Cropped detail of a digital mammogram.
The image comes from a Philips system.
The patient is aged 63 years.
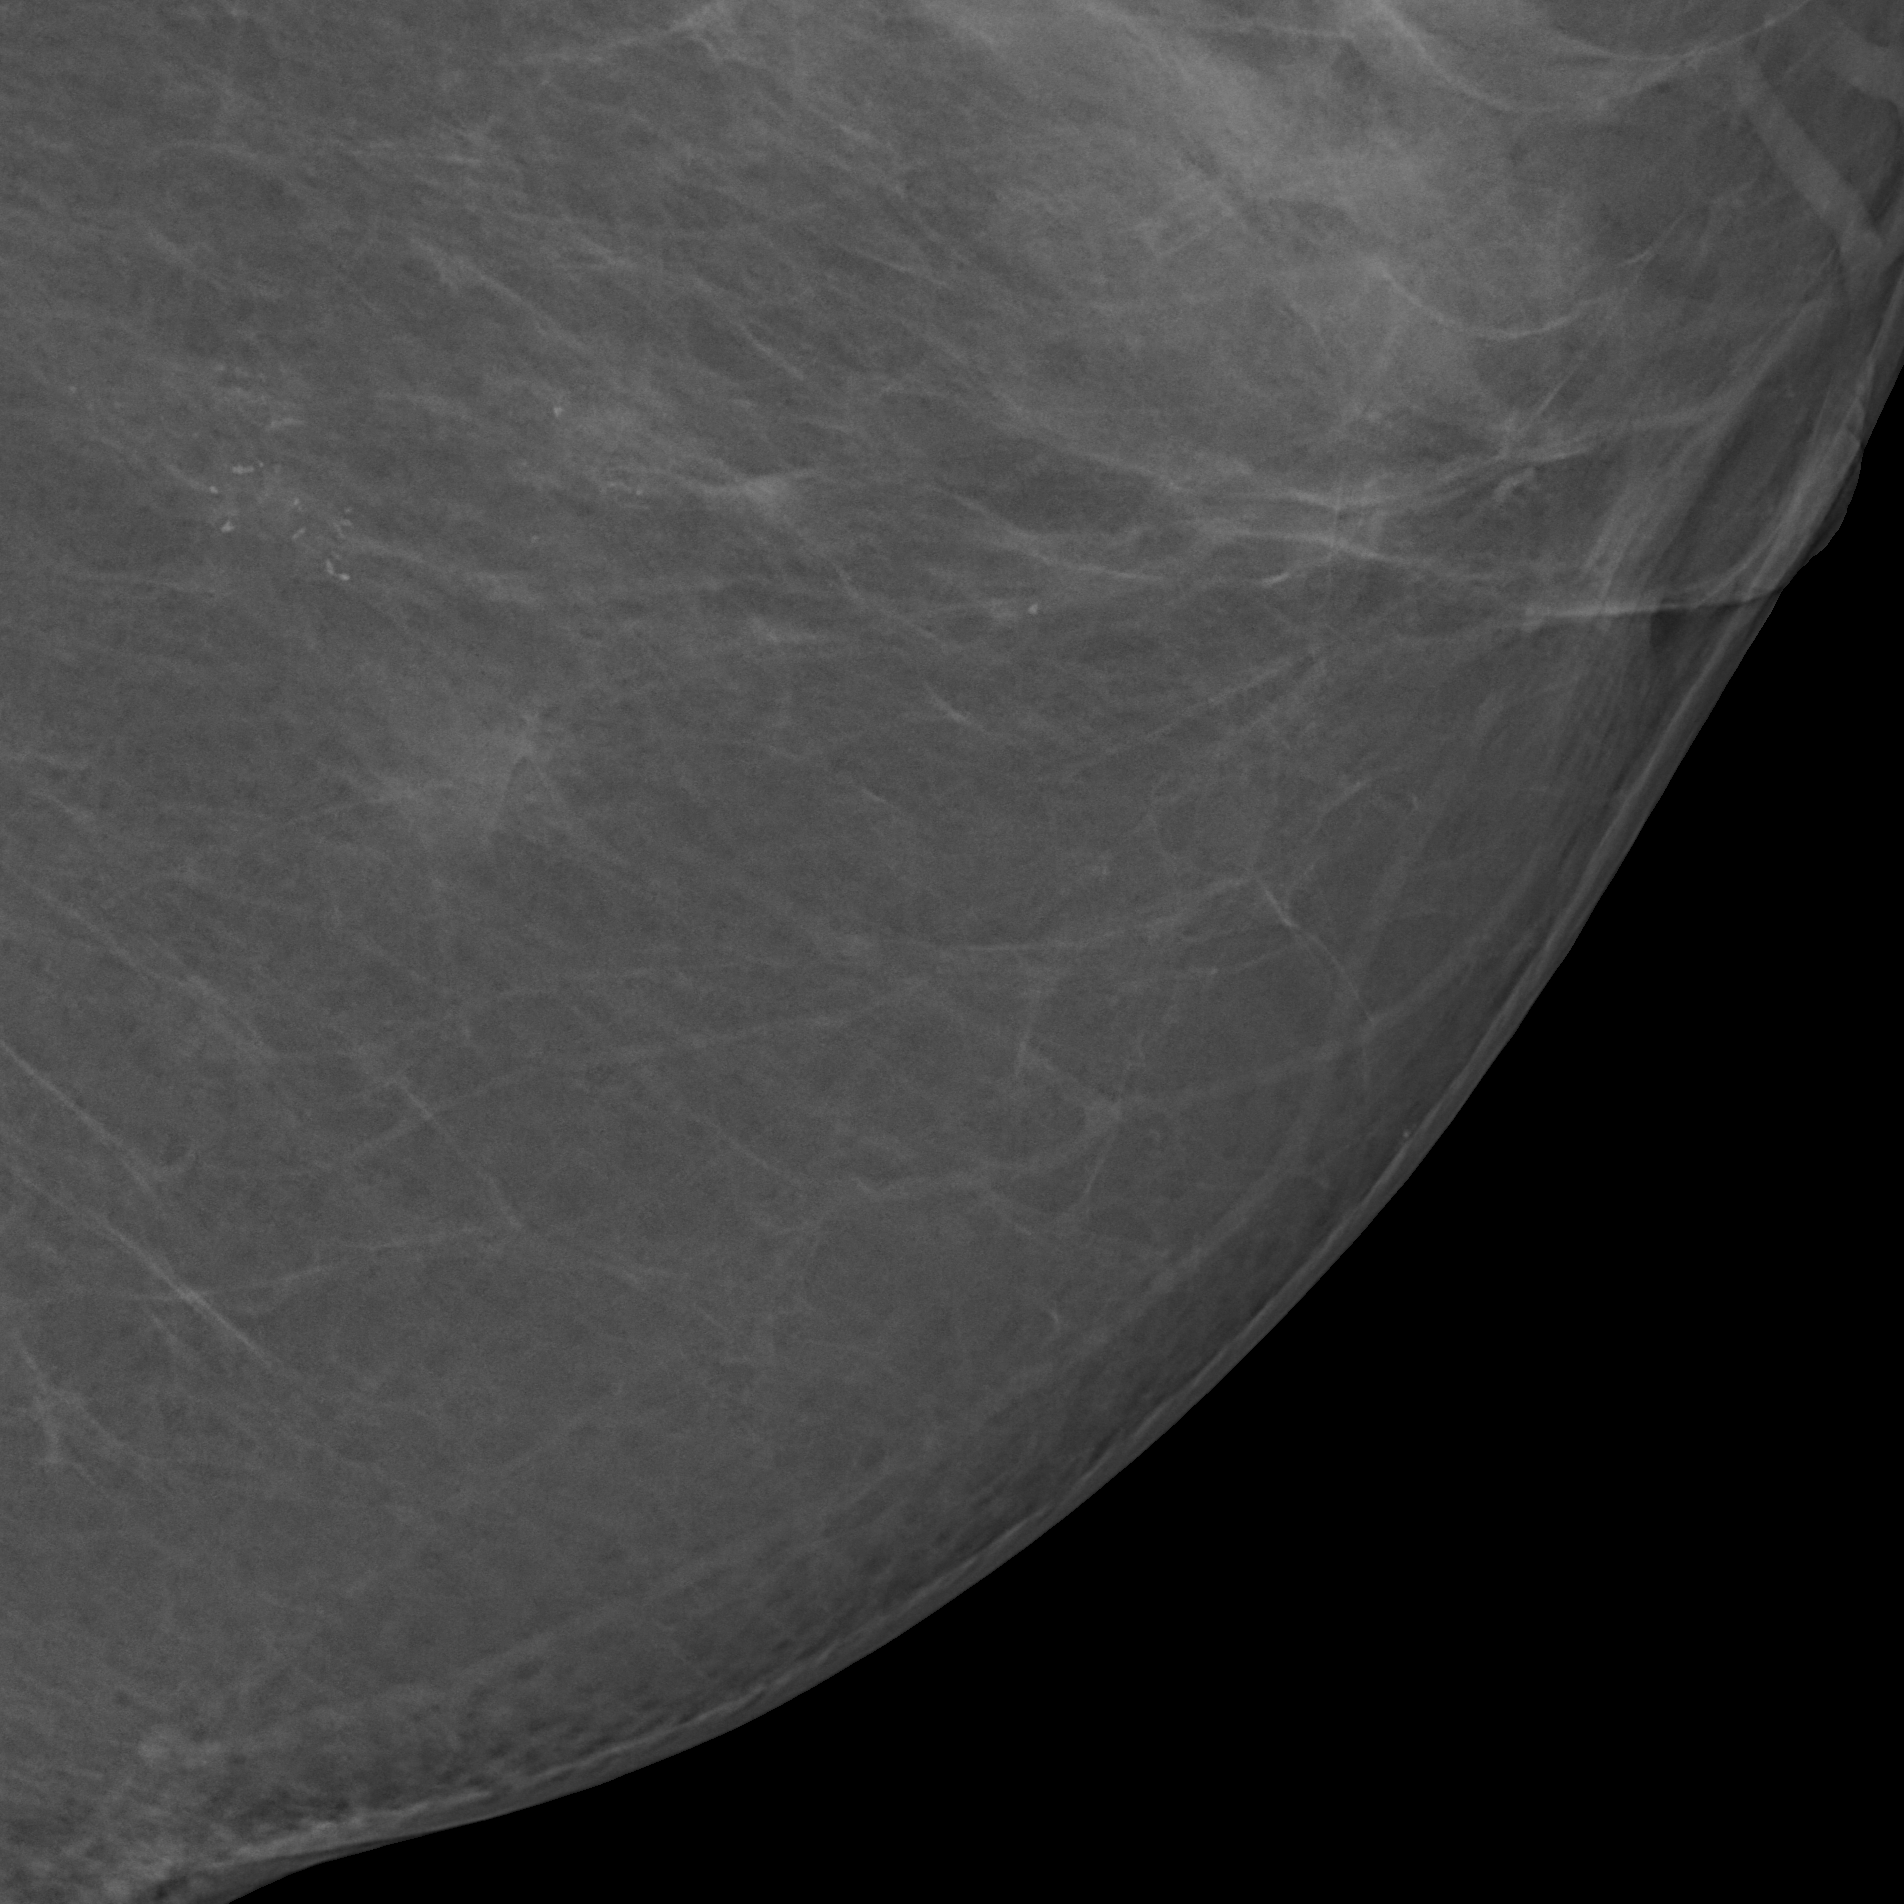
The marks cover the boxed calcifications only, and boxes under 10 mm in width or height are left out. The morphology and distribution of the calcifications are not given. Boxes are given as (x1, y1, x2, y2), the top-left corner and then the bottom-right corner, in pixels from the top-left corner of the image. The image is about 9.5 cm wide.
Marked calcifications: (41, 339, 732, 631)
Box size (width x height): about 35 x 15 mm